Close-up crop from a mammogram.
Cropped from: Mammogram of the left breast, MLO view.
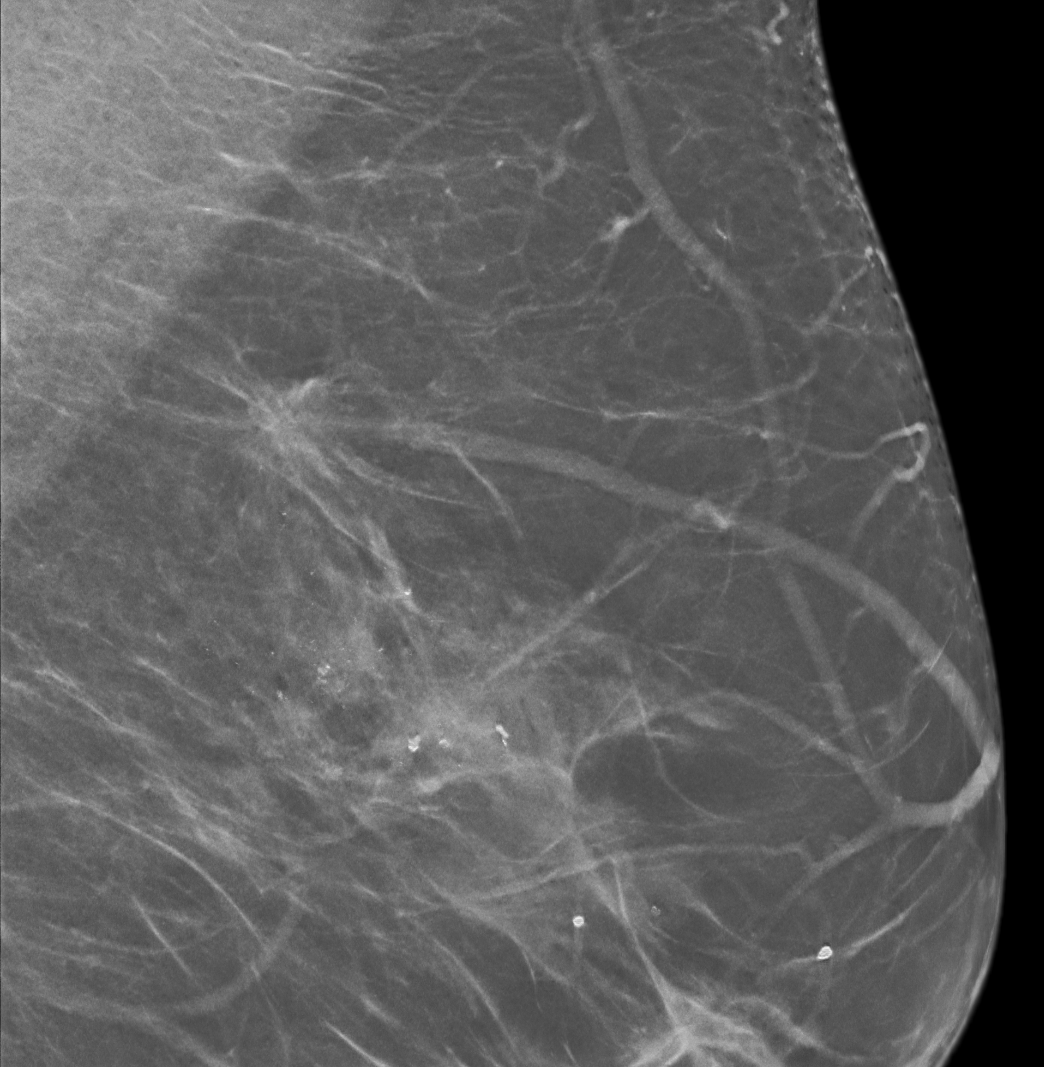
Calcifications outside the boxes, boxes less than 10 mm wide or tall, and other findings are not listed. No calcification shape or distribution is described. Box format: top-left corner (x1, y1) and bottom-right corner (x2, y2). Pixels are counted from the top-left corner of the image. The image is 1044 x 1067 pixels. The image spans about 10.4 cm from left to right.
{"finding": "microcalcifications", "boxes": [{"x1": 243, "y1": 535, "x2": 584, "y2": 846}], "box_sizes": ["34 x 31 mm"]}